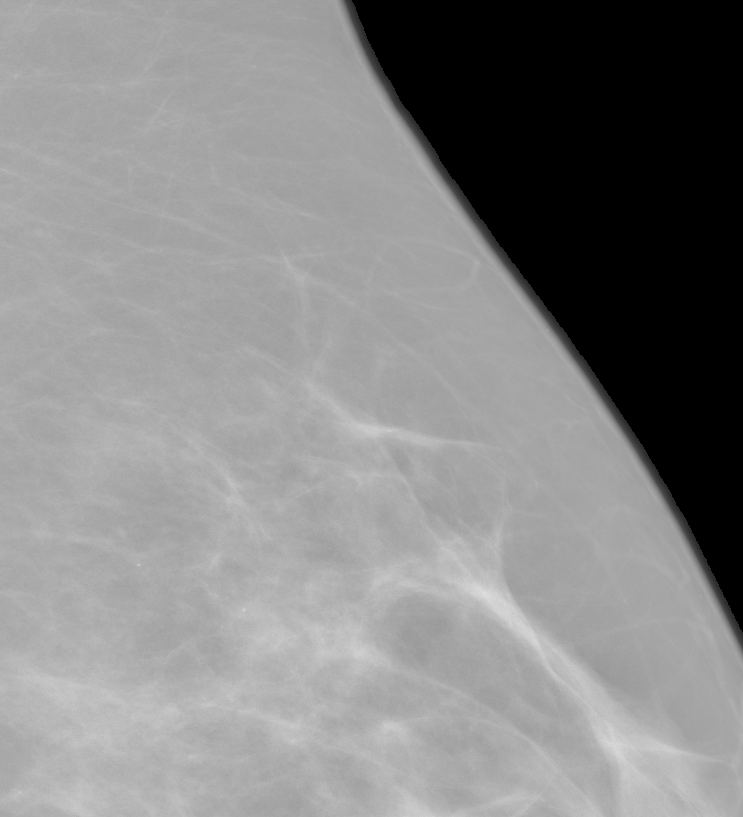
Cropped detail of a digital mammogram.
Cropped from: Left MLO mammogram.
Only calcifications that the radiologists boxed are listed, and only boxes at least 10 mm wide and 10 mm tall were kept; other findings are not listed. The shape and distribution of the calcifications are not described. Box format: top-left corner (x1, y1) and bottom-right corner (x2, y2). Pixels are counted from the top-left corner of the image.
In the image, one box marks calcifications, at (x1=99, y1=514, x2=371, y2=672).